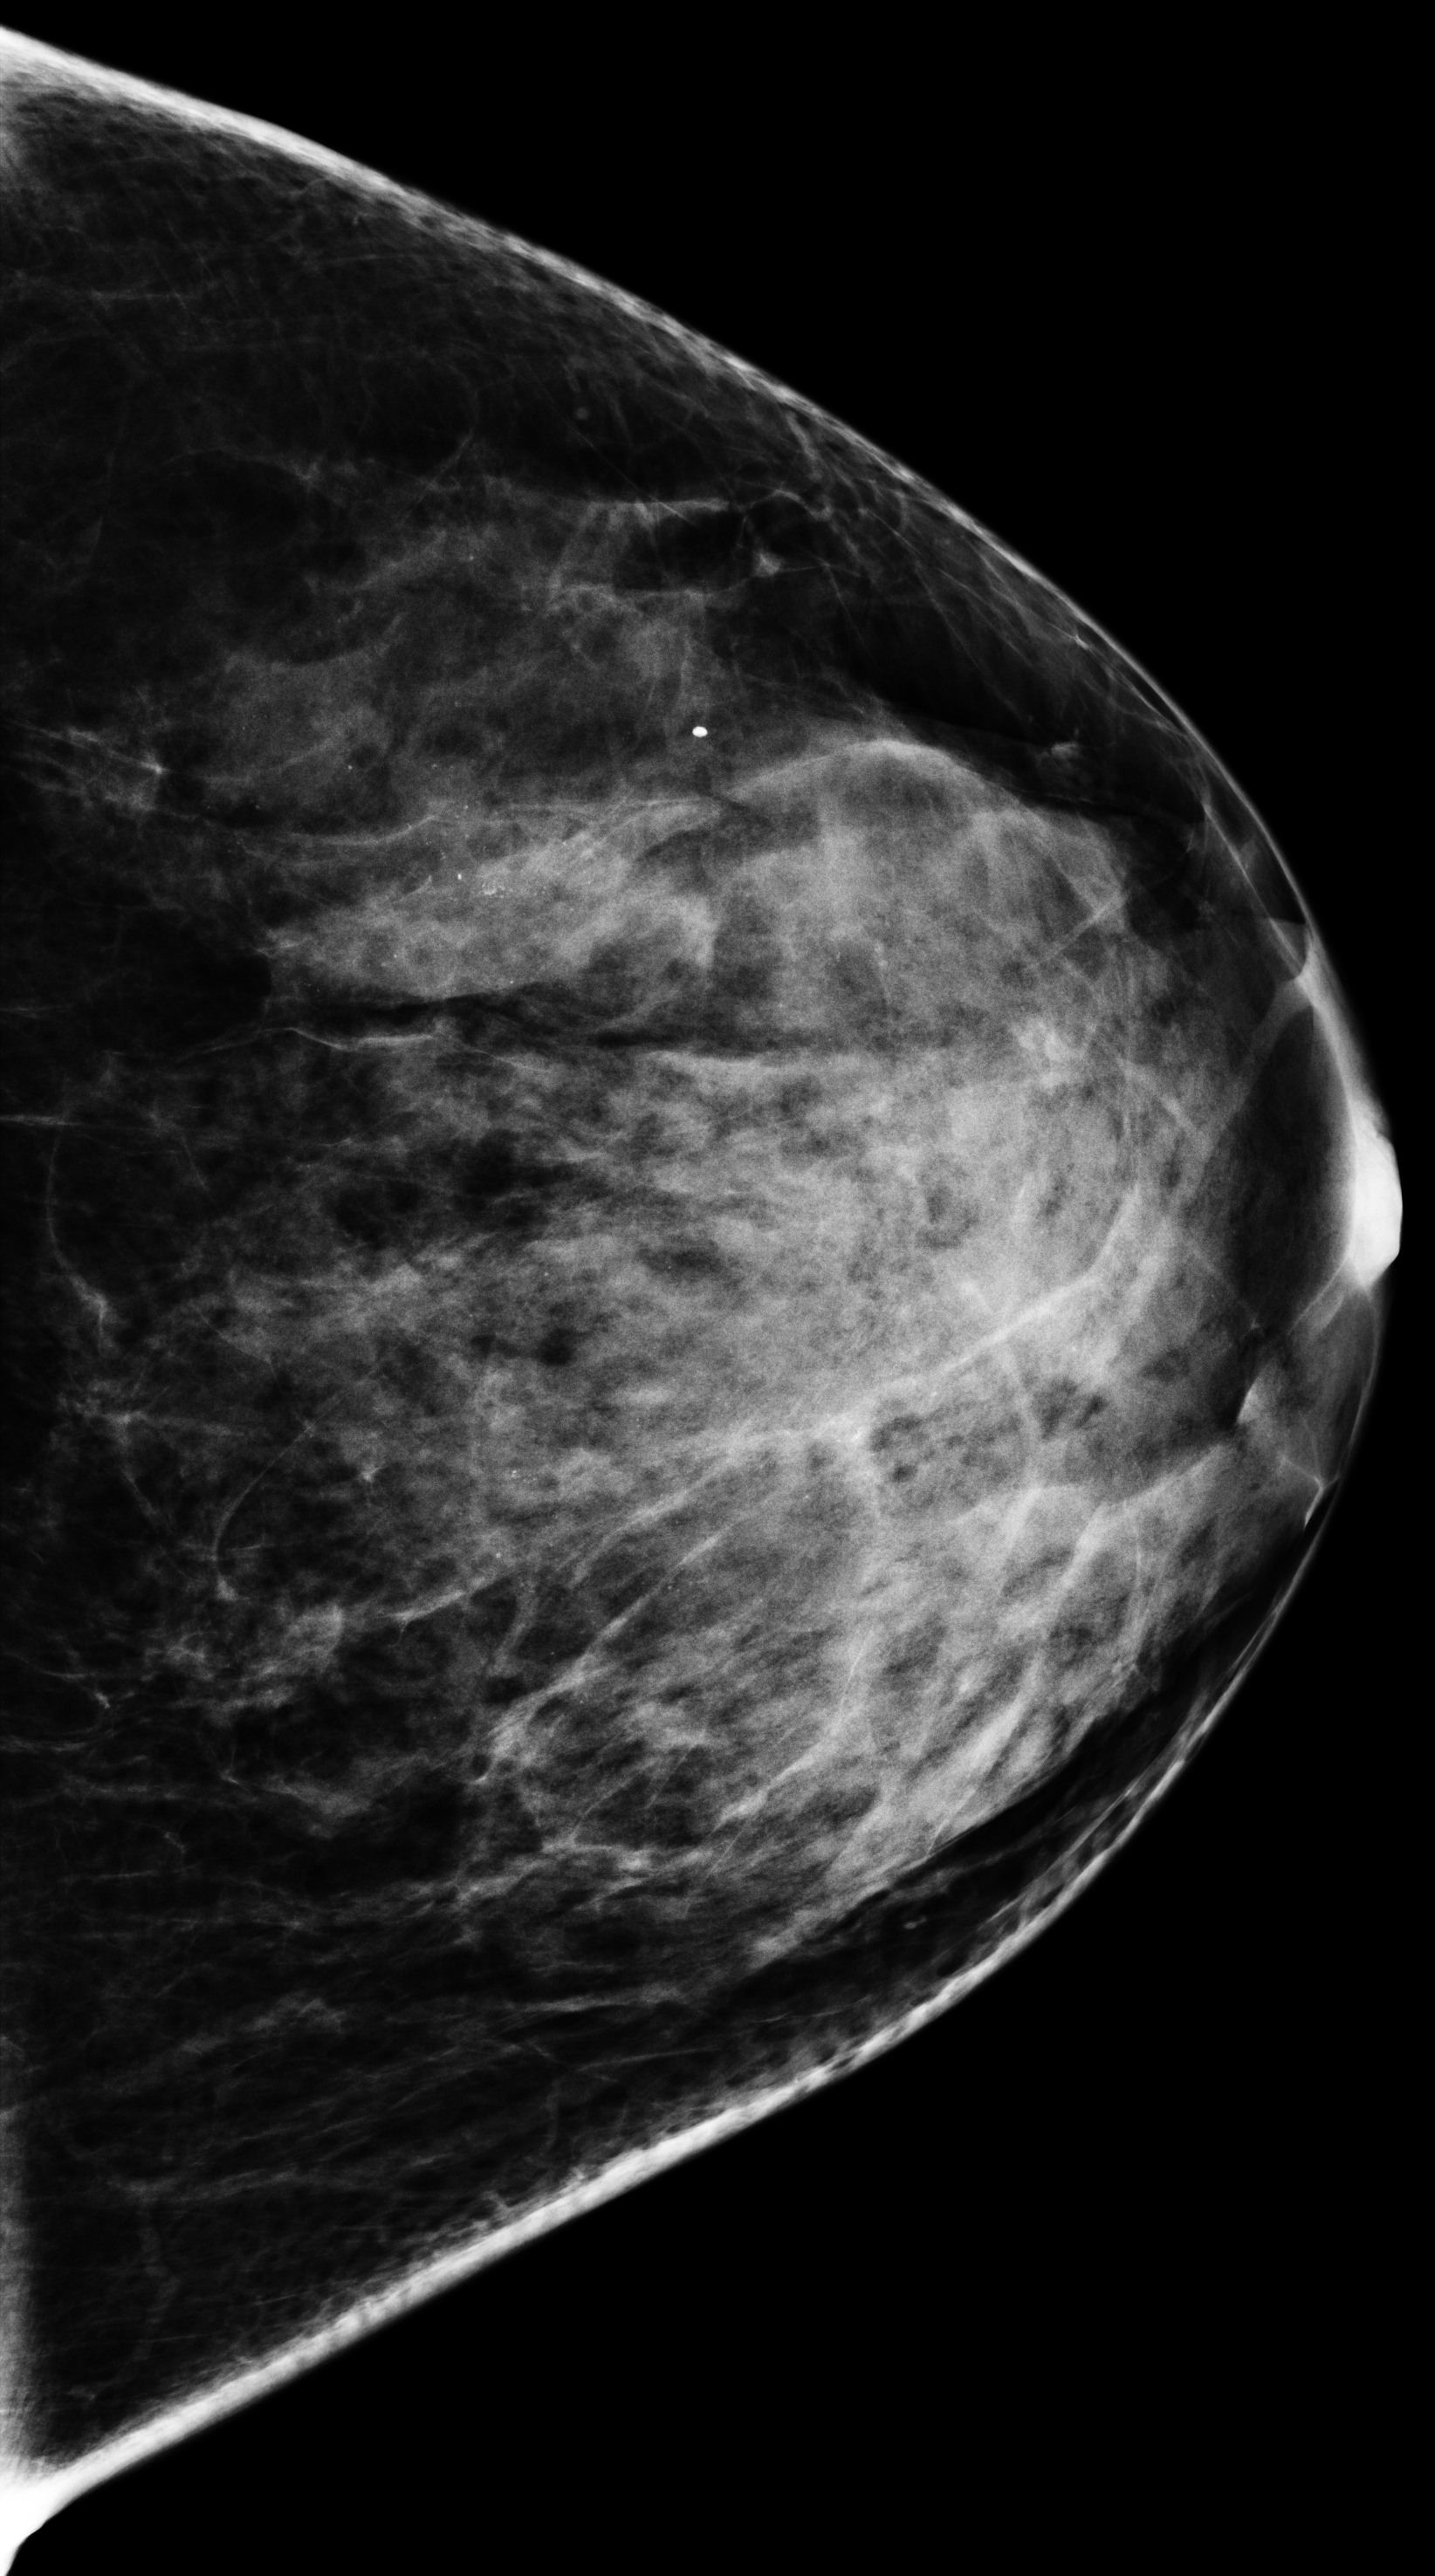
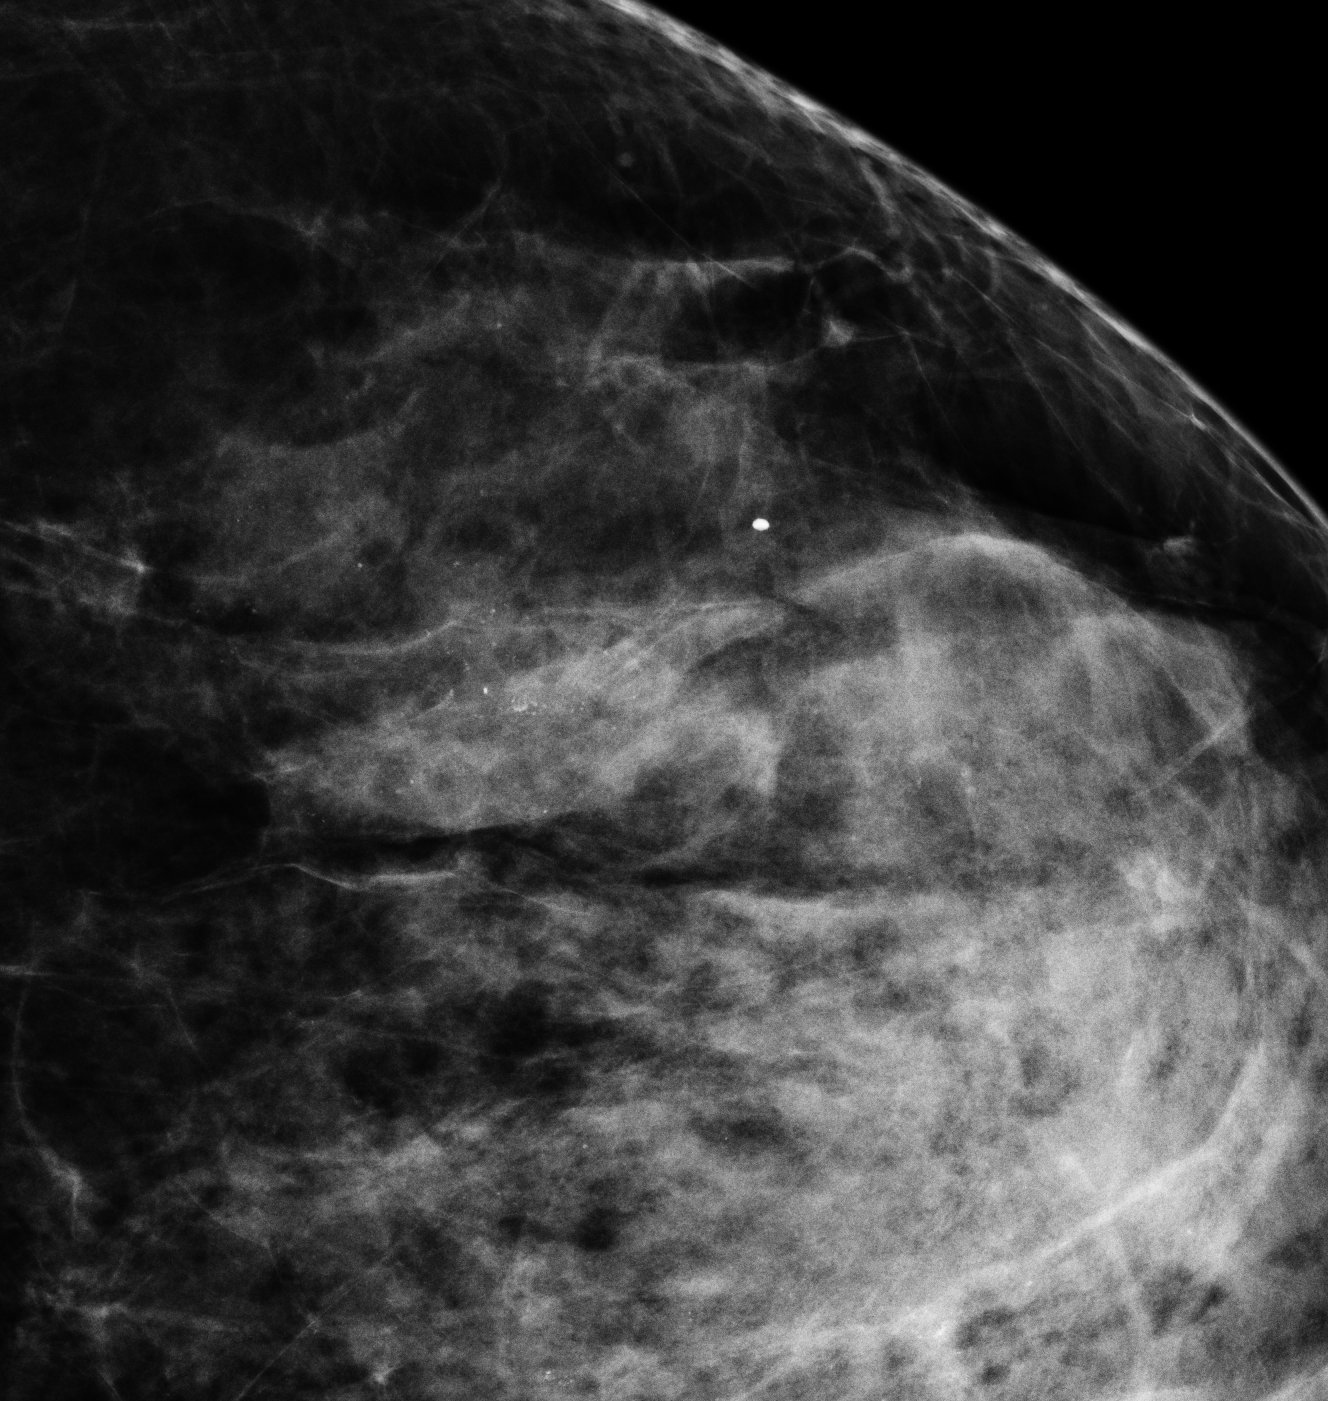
Mammogram of the left breast, craniocaudal view.
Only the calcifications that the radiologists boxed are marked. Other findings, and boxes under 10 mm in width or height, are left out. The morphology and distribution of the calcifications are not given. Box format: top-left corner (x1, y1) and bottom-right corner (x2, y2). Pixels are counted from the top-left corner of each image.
Marked in image 1: microcalcifications, at {"x1": 293, "y1": 533, "x2": 786, "y2": 1052}.
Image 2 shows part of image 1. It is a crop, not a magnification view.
In image 2, one box marks microcalcifications, at {"x1": 295, "y1": 297, "x2": 860, "y2": 892}.